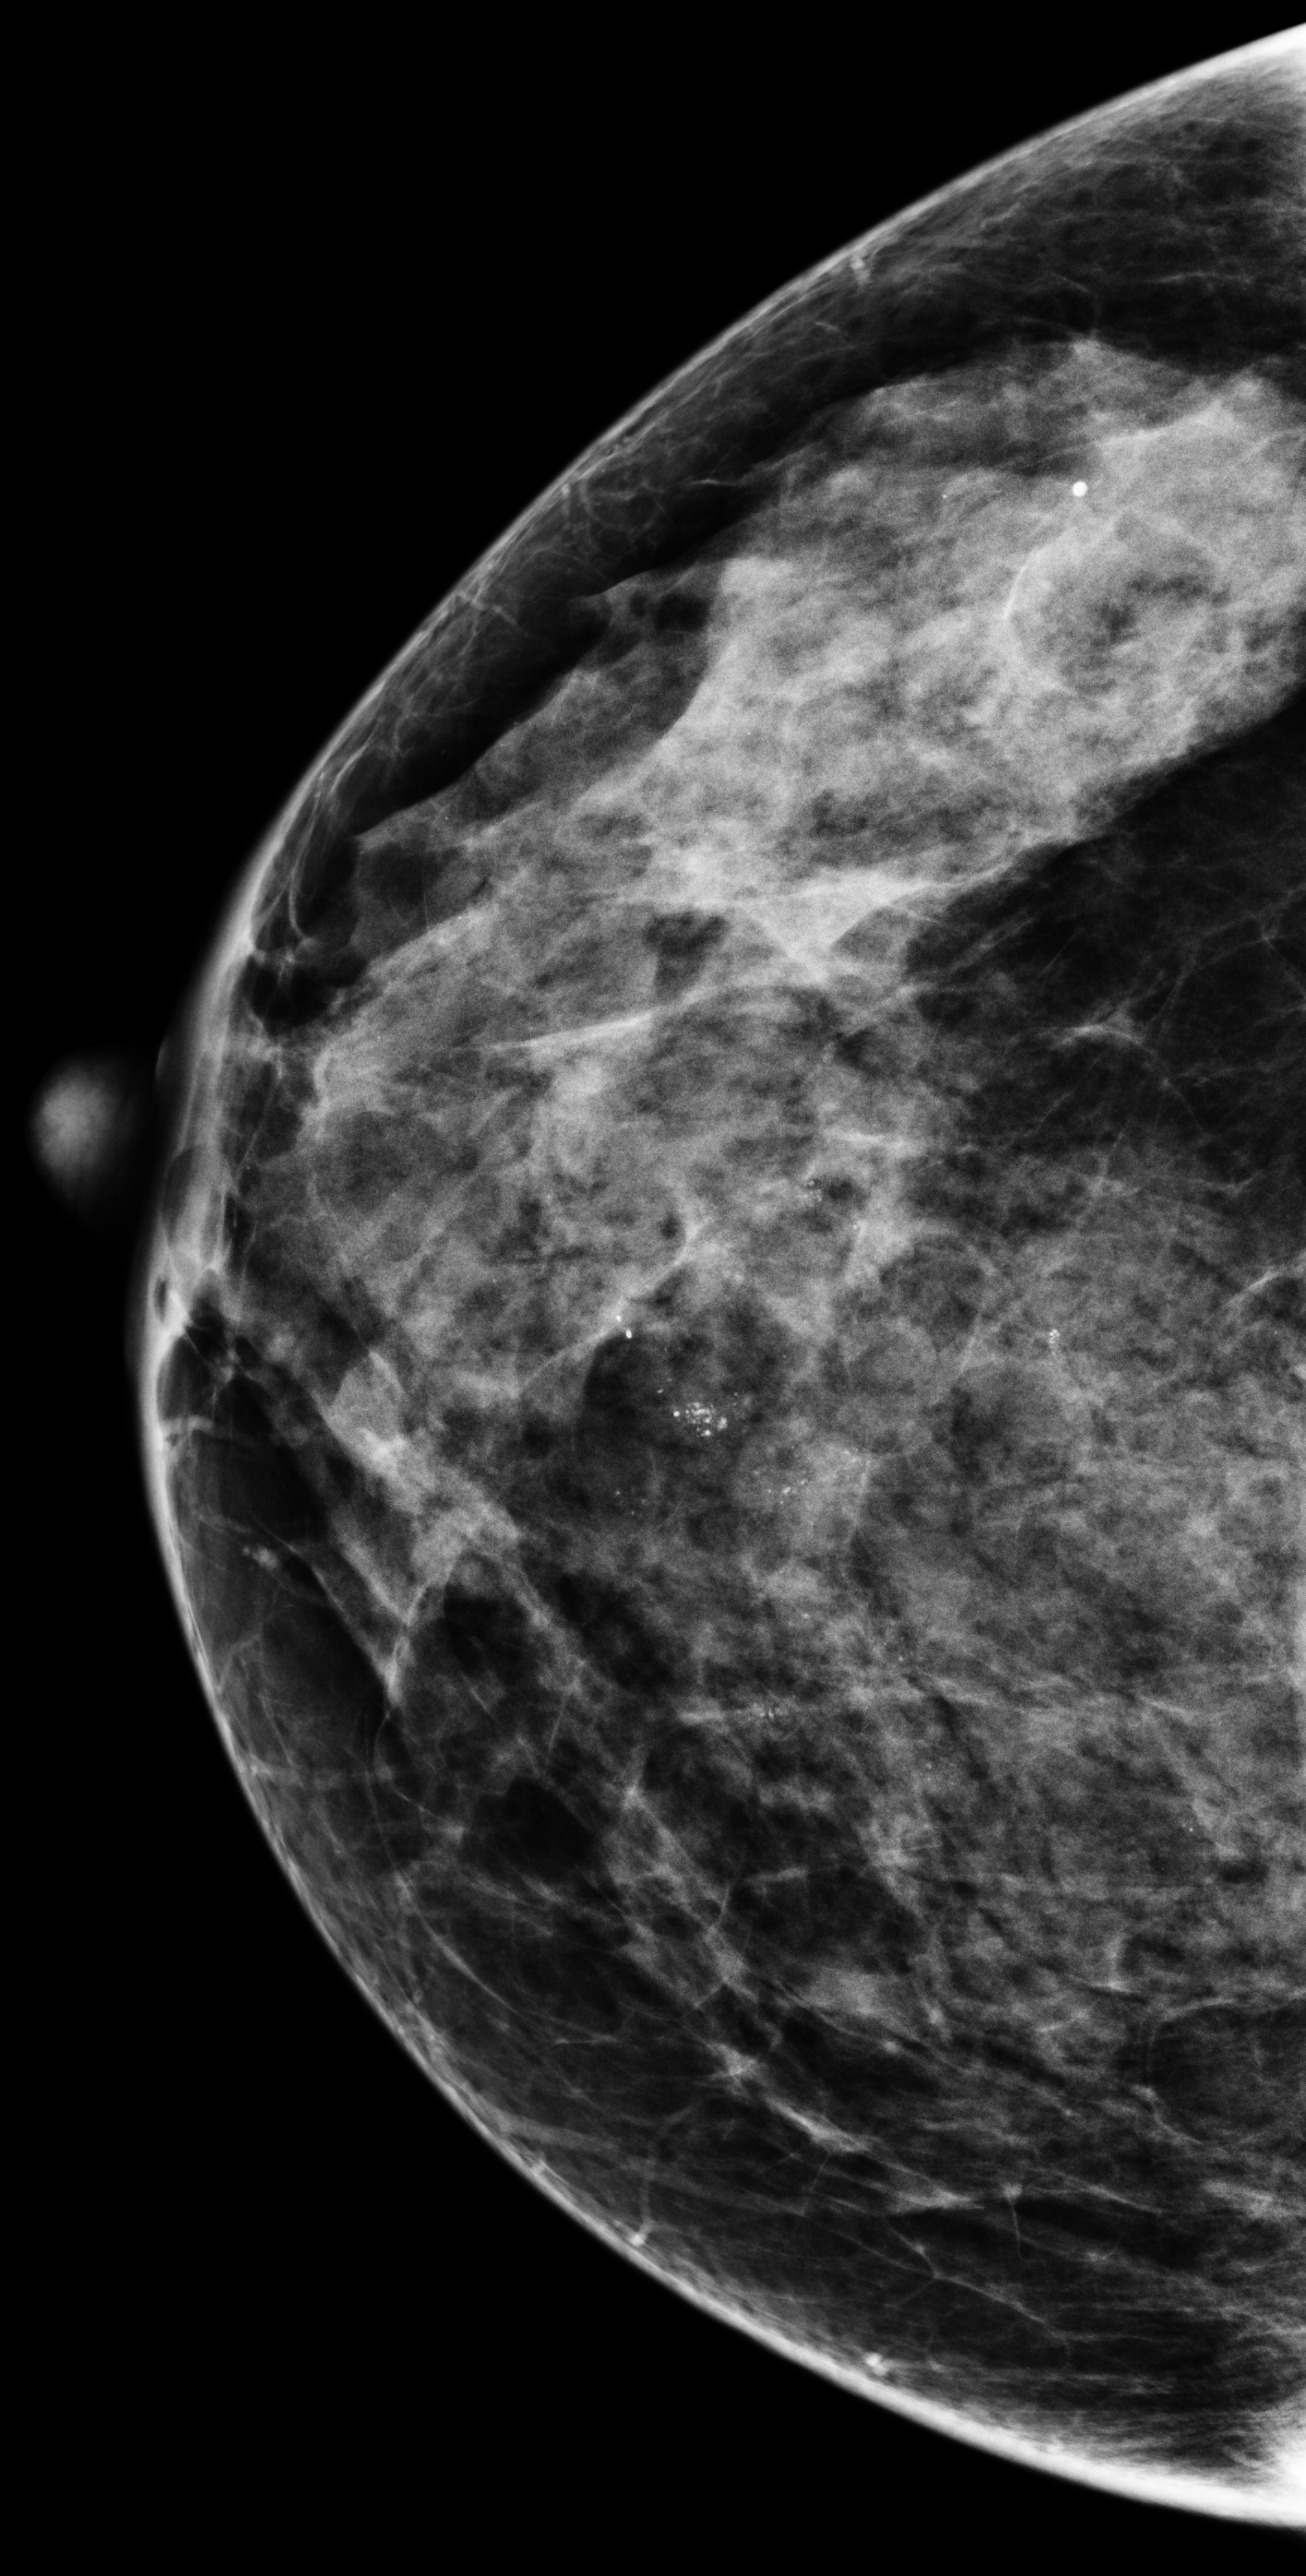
Right CC mammogram.
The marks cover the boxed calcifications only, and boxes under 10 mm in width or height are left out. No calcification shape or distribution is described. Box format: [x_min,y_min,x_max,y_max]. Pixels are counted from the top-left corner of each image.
{"image": 1, "finding": "calcifications", "boxes": [[614,1276,979,1796]]}
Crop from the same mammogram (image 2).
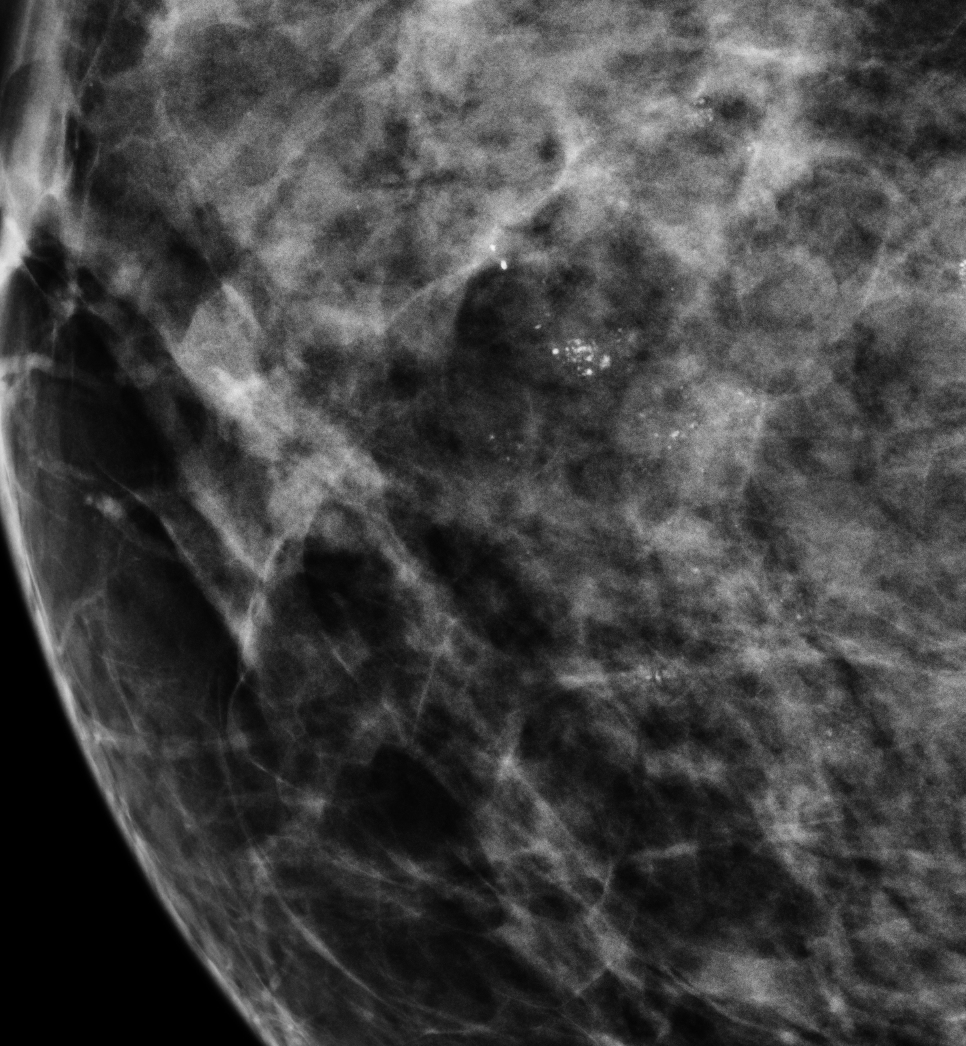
{"image": 2, "finding": "calcifications", "boxes": [[488,202,883,766]]}